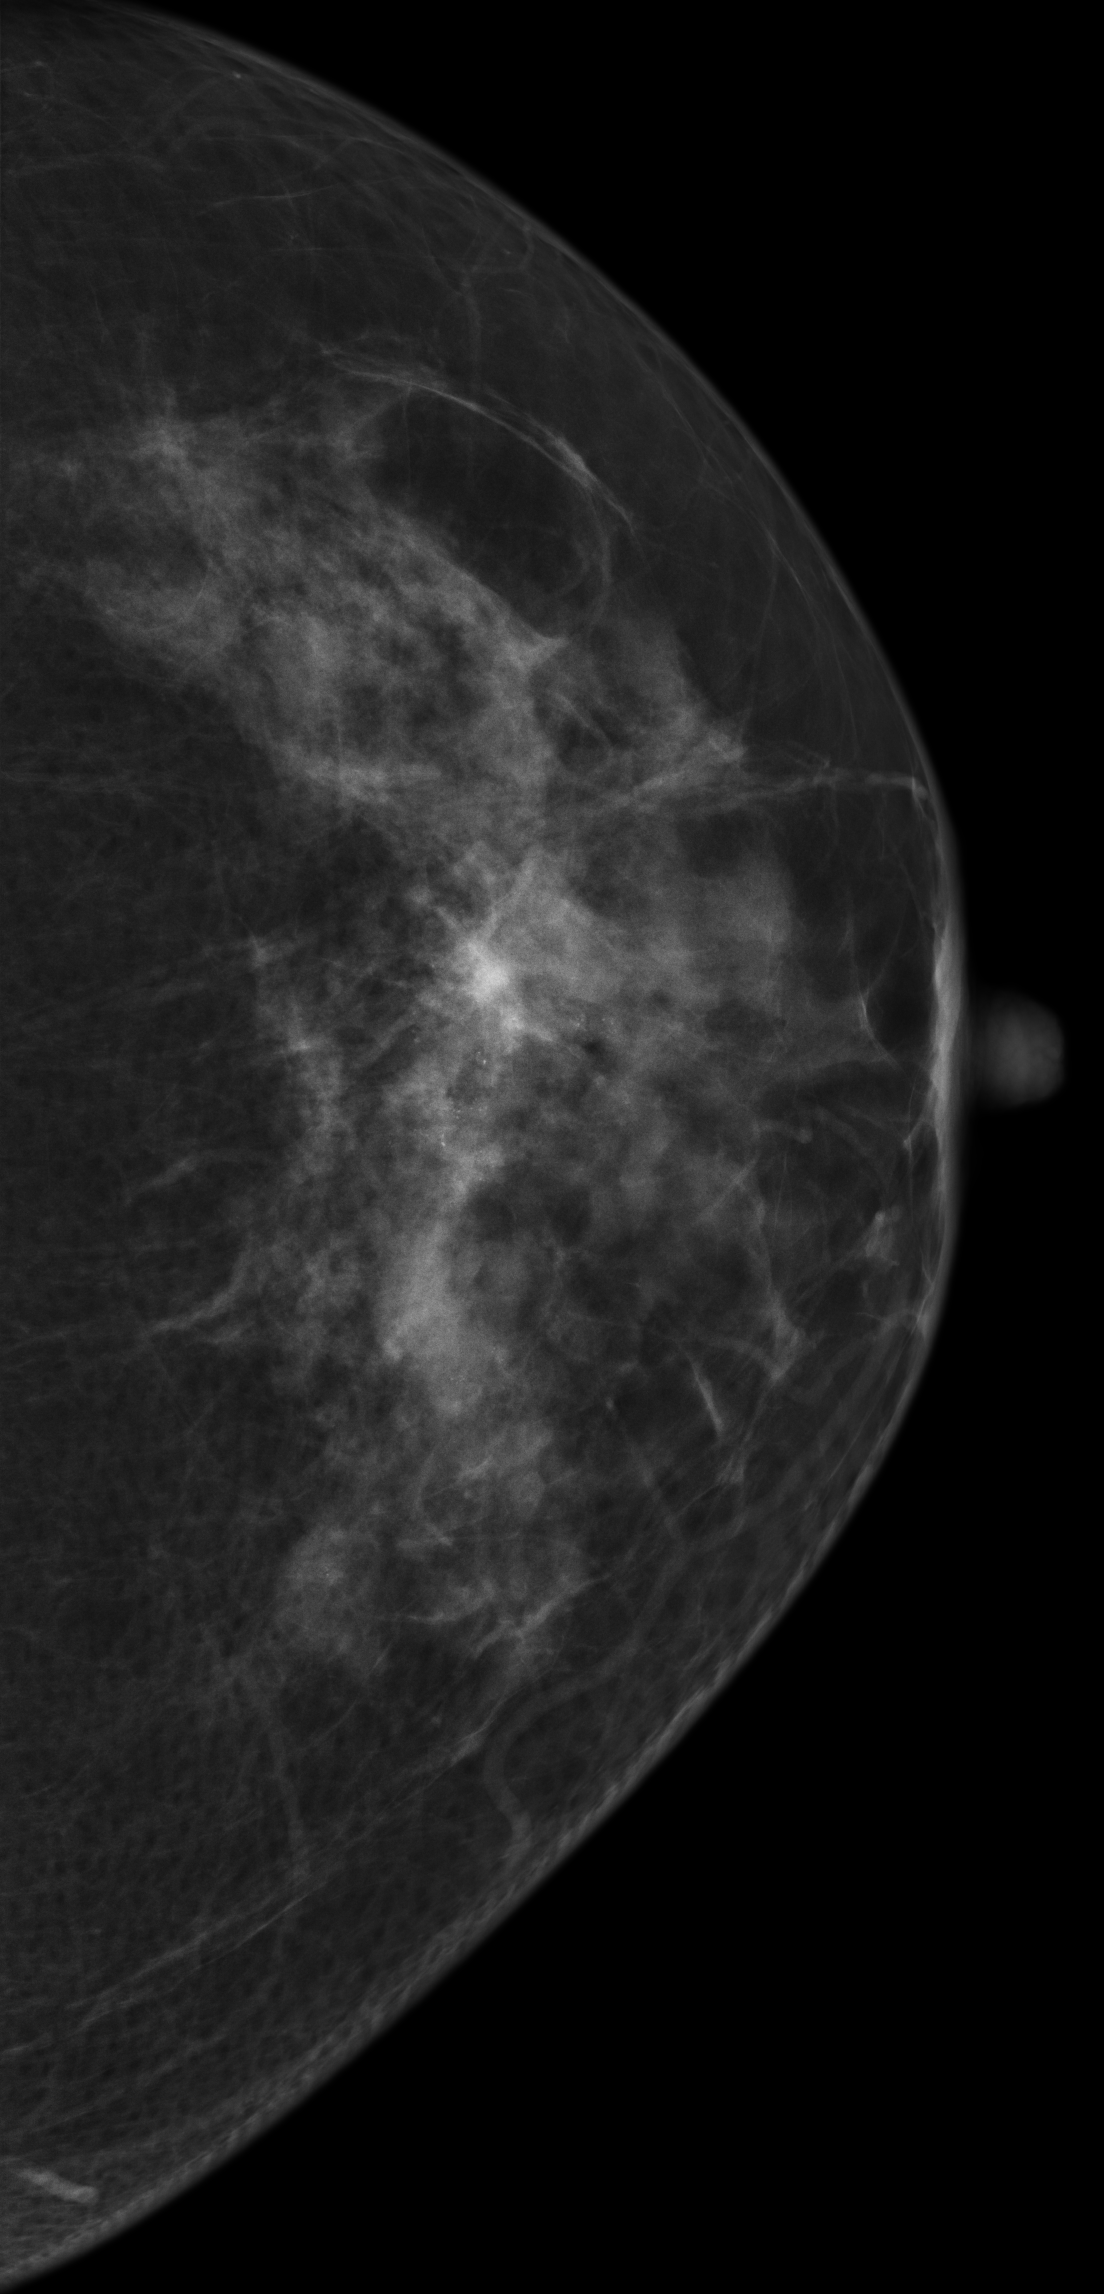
Mammogram of the left breast, CC view.
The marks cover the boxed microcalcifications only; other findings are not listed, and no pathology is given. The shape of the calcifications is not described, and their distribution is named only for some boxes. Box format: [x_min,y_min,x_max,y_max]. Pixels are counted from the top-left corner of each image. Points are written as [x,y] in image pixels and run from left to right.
Marked microcalcifications in image 1: [375,935,635,1186]
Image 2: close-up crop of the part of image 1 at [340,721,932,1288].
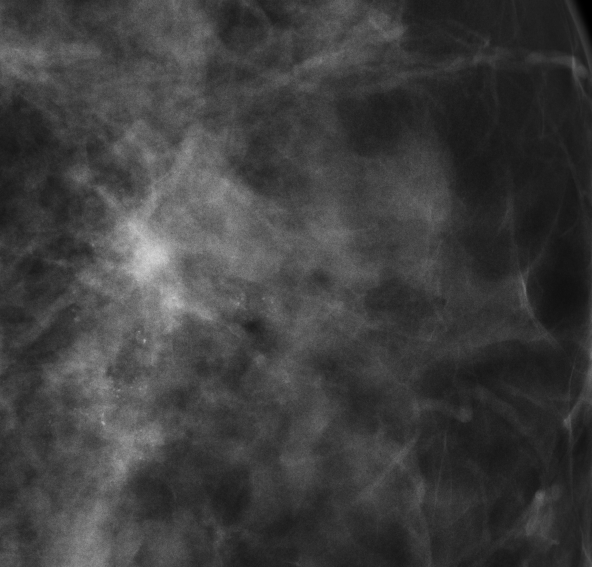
Marked microcalcifications in image 2: [35,214,295,465]
Number of individually marked calcifications in image 2: 16
Positions: [76,319]; [93,244]; [102,414]; [103,423]; [117,396]; [119,390]; [131,387]; [136,378]; [139,331]; [140,389]; [140,457]; [144,340]; [238,303]; [242,298]; [263,298]; [272,301]